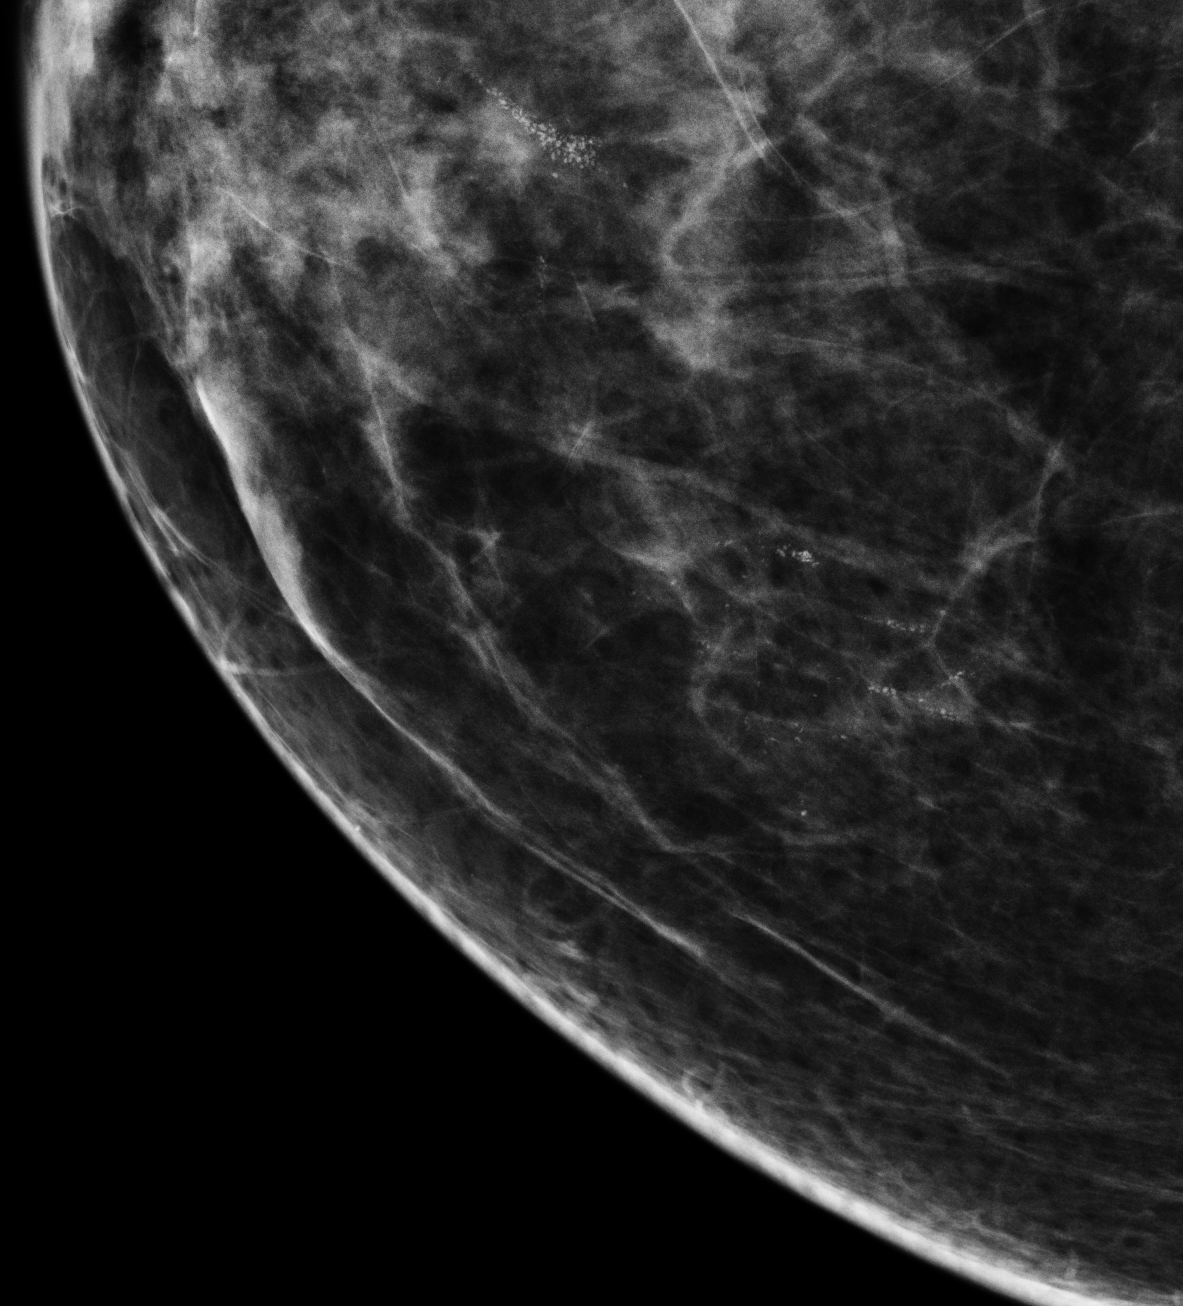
This image is cropped from a mammogram.
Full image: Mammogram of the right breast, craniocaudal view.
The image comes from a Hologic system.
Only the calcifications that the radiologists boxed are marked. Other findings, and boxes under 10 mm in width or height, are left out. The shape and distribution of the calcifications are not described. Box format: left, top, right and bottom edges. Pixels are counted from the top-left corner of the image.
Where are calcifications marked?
In the image, two boxes mark calcifications, at {"left": 416, "top": 45, "right": 648, "bottom": 219} and {"left": 648, "top": 490, "right": 1057, "bottom": 840}.